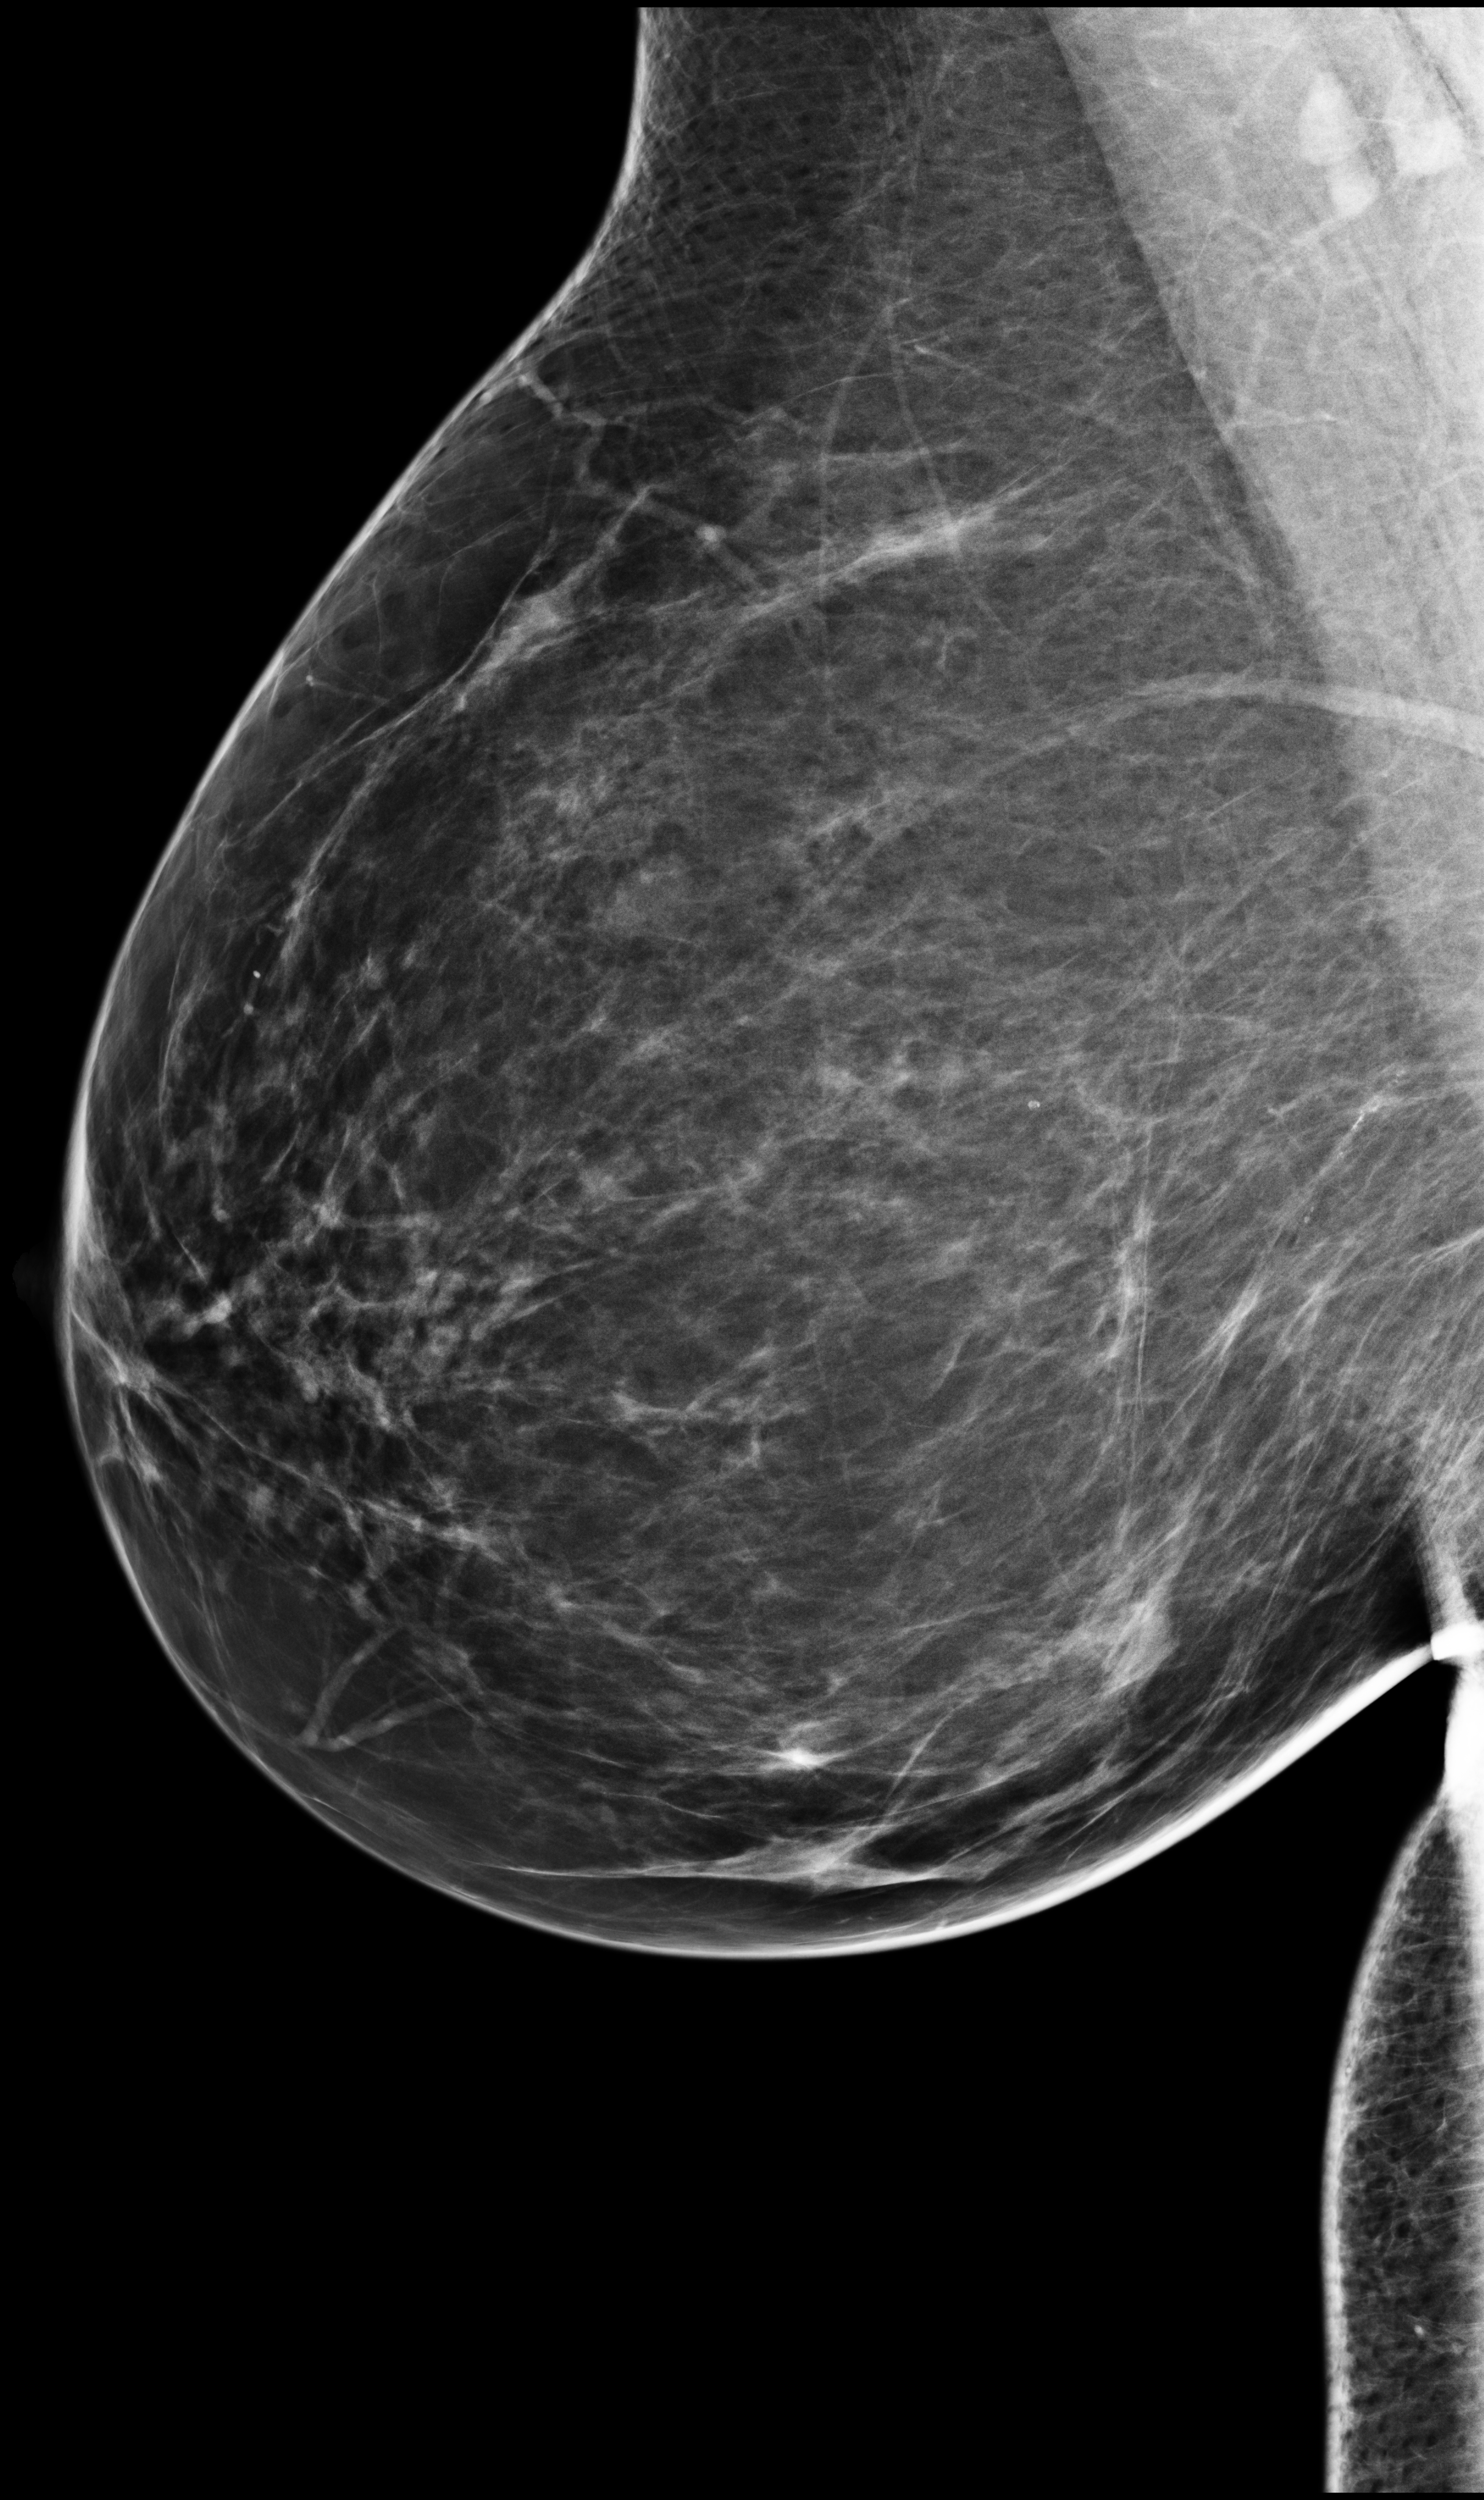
Mammogram of the right breast, MLO view.
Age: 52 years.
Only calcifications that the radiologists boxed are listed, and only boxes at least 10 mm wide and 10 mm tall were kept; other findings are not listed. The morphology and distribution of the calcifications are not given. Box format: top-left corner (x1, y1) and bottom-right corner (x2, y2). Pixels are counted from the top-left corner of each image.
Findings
In image 1, one box marks calcifications, at {"x1": 1287, "y1": 1057, "x2": 1424, "y2": 1246}.
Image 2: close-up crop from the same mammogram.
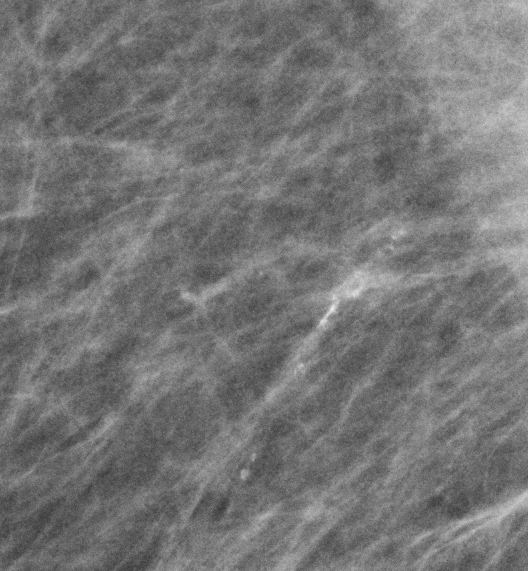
The marked calcifications lie within {"x1": 212, "y1": 208, "x2": 437, "y2": 518} in image 2.